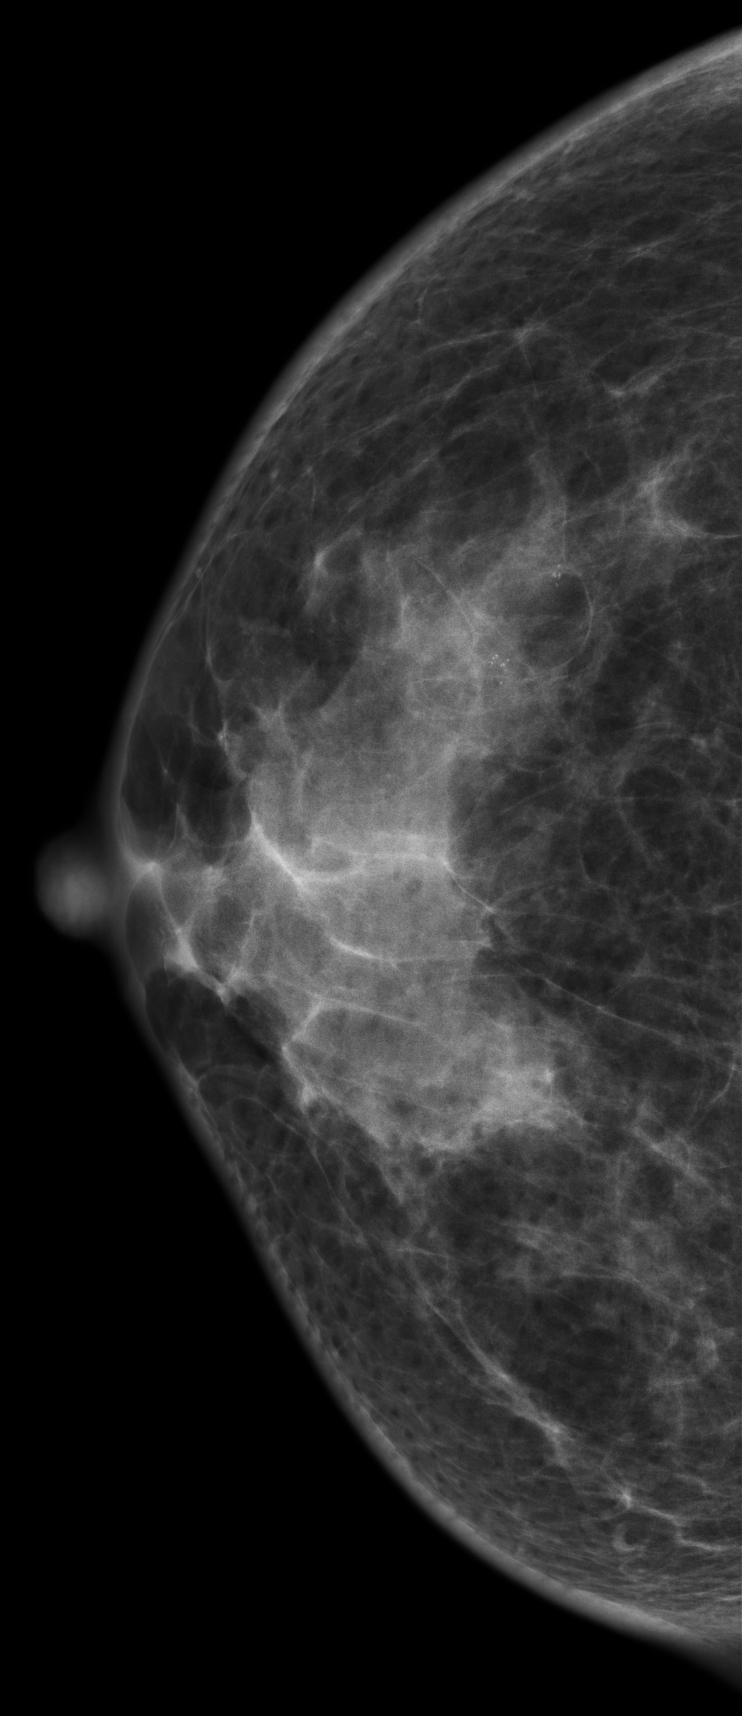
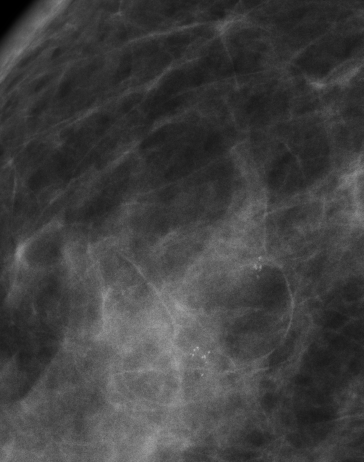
Mammogram of the right breast, craniocaudal view.
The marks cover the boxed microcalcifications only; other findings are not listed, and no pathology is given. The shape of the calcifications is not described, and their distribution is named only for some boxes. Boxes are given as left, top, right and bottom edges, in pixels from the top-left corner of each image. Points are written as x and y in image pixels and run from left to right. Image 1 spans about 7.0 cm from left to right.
Marked microcalcifications in image 1: {"left": 460, "top": 551, "right": 594, "bottom": 699}
Box size (width x height): about 13 x 14 mm
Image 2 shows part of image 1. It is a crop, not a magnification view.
Marked microcalcifications in image 2: {"left": 161, "top": 243, "right": 295, "bottom": 391}
Number of individually marked calcifications in image 2: 11
Positions: {"x": 193, "y": 355}; {"x": 194, "y": 350}; {"x": 197, "y": 347}; {"x": 202, "y": 374}; {"x": 204, "y": 356}; {"x": 206, "y": 362}; {"x": 208, "y": 352}; {"x": 255, "y": 266}; {"x": 258, "y": 277}; {"x": 260, "y": 257}; {"x": 260, "y": 267}